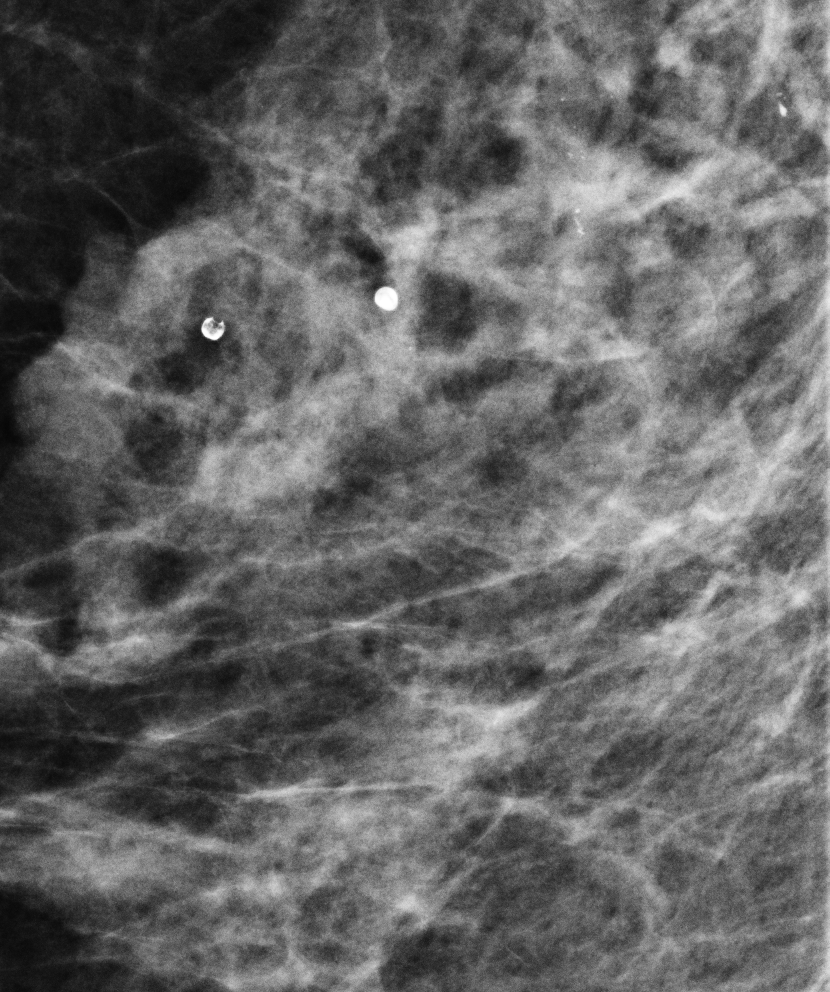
This image is cropped from a mammogram.
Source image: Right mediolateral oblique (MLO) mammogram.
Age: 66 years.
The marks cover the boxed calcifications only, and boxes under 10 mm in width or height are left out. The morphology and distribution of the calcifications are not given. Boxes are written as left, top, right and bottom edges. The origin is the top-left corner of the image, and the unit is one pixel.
Calcifications are marked (one box): (left=526, top=89, right=806, bottom=247).